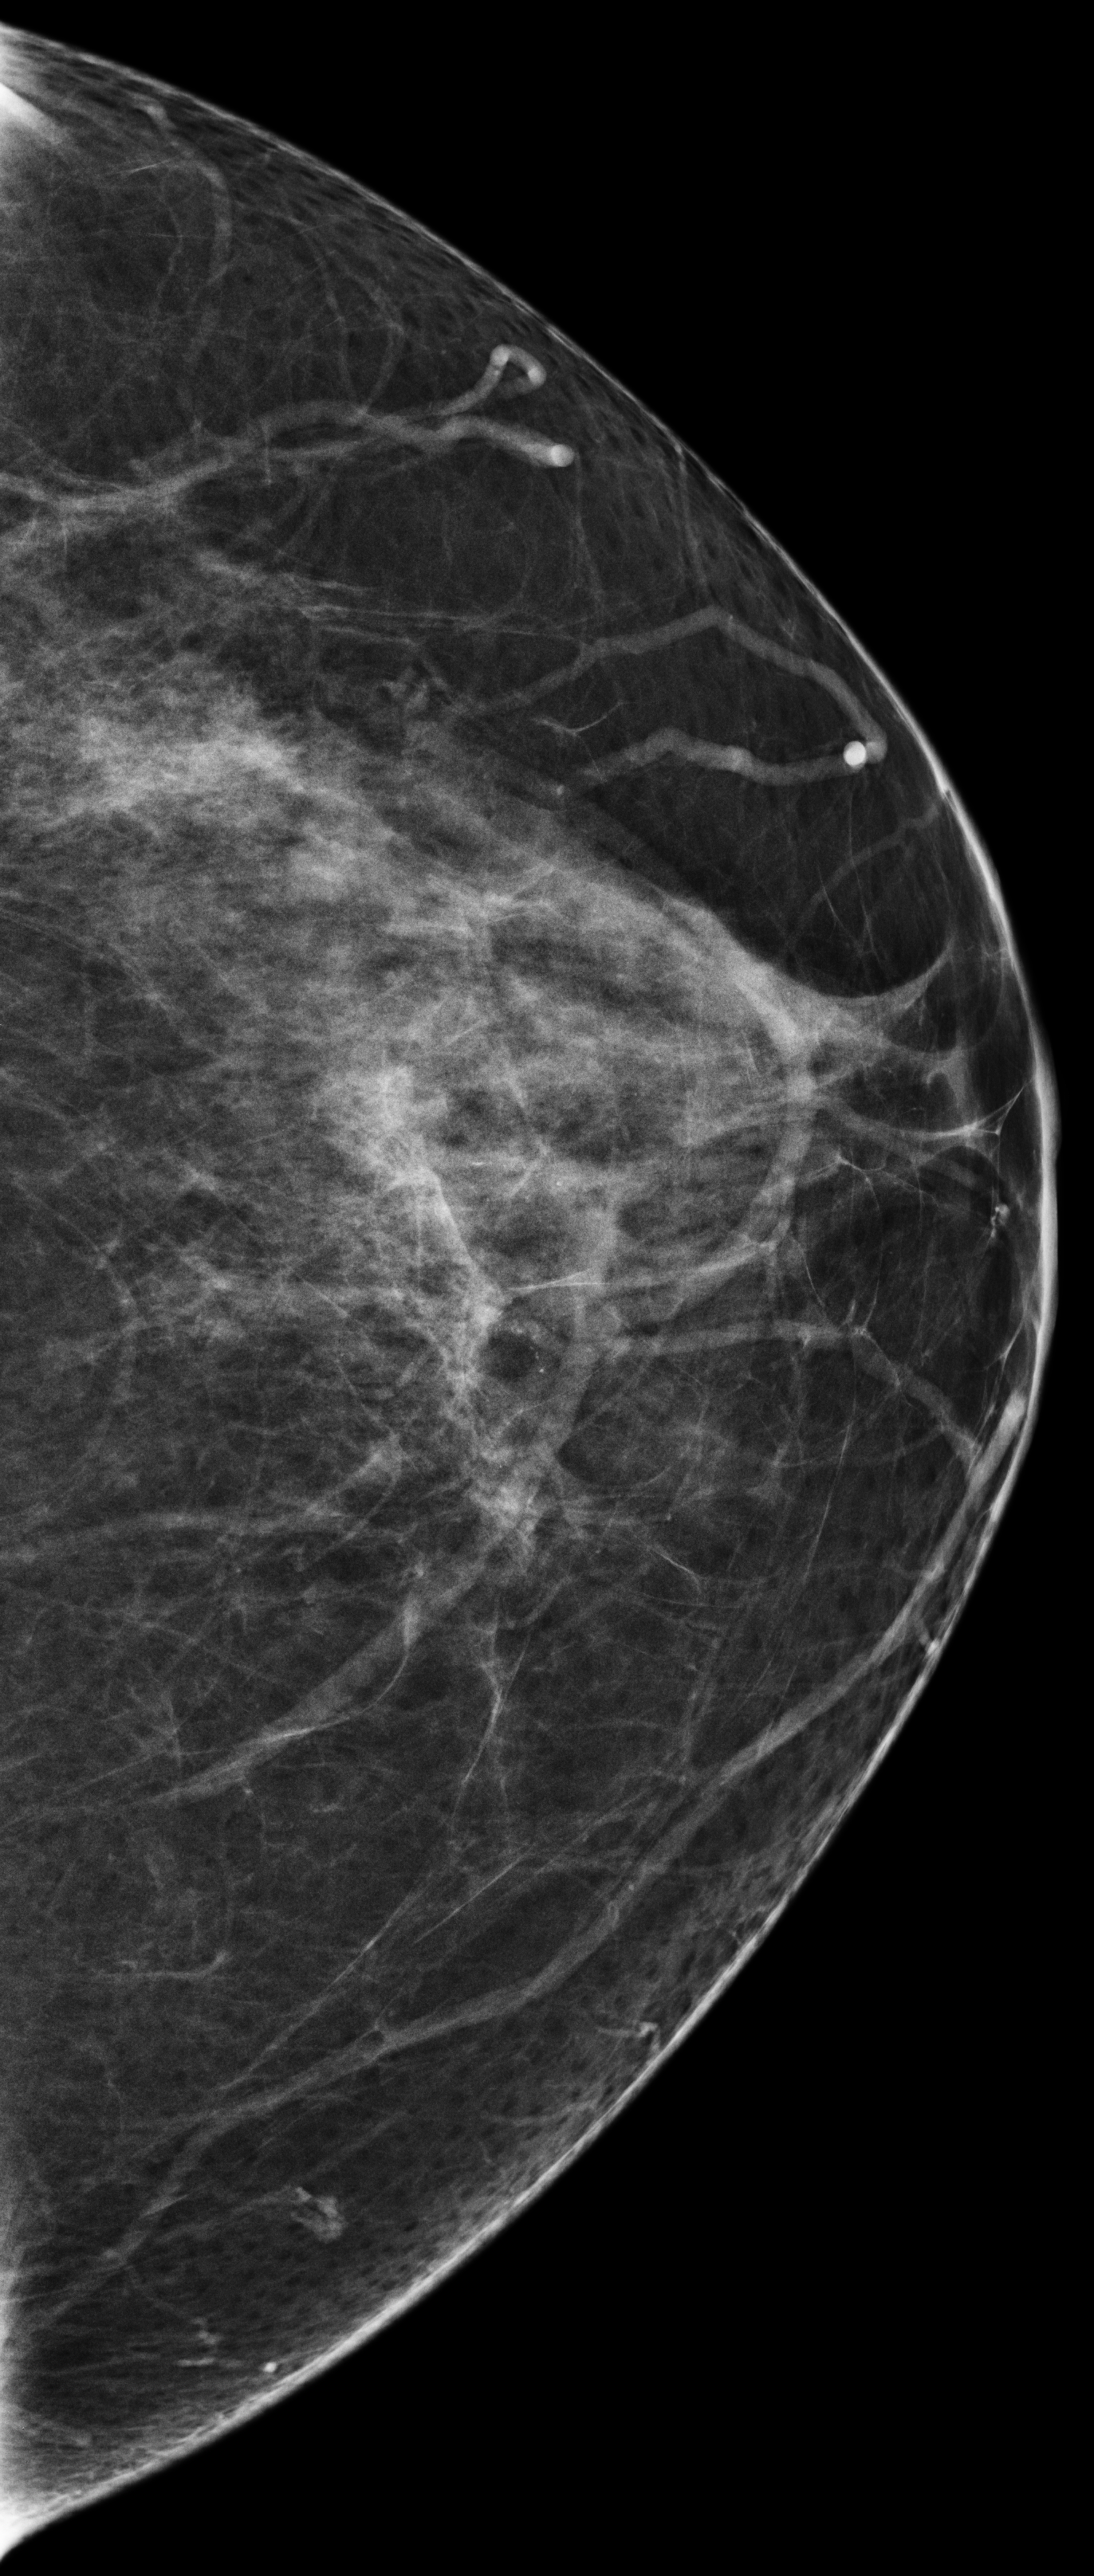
Examination: mammography. Left breast, craniocaudal (CC) view.
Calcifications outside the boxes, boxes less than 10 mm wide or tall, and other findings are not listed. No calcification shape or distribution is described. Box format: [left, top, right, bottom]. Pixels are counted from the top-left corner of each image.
Marked in image 1: microcalcifications, at [445, 1259, 578, 1412].
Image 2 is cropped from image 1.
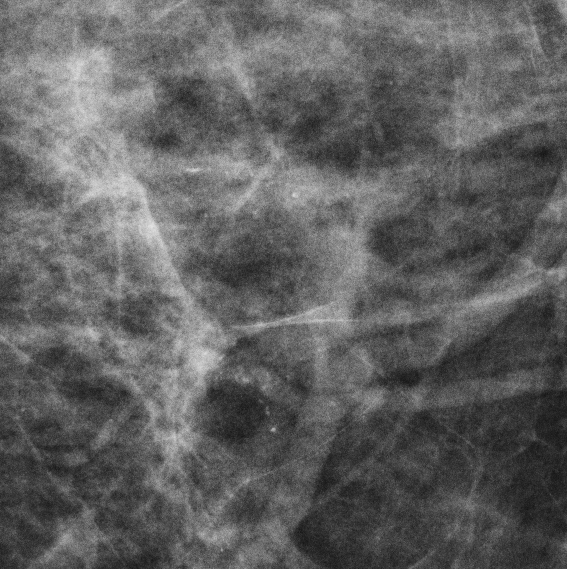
In image 2, one box marks microcalcifications, at [152, 290, 319, 481].